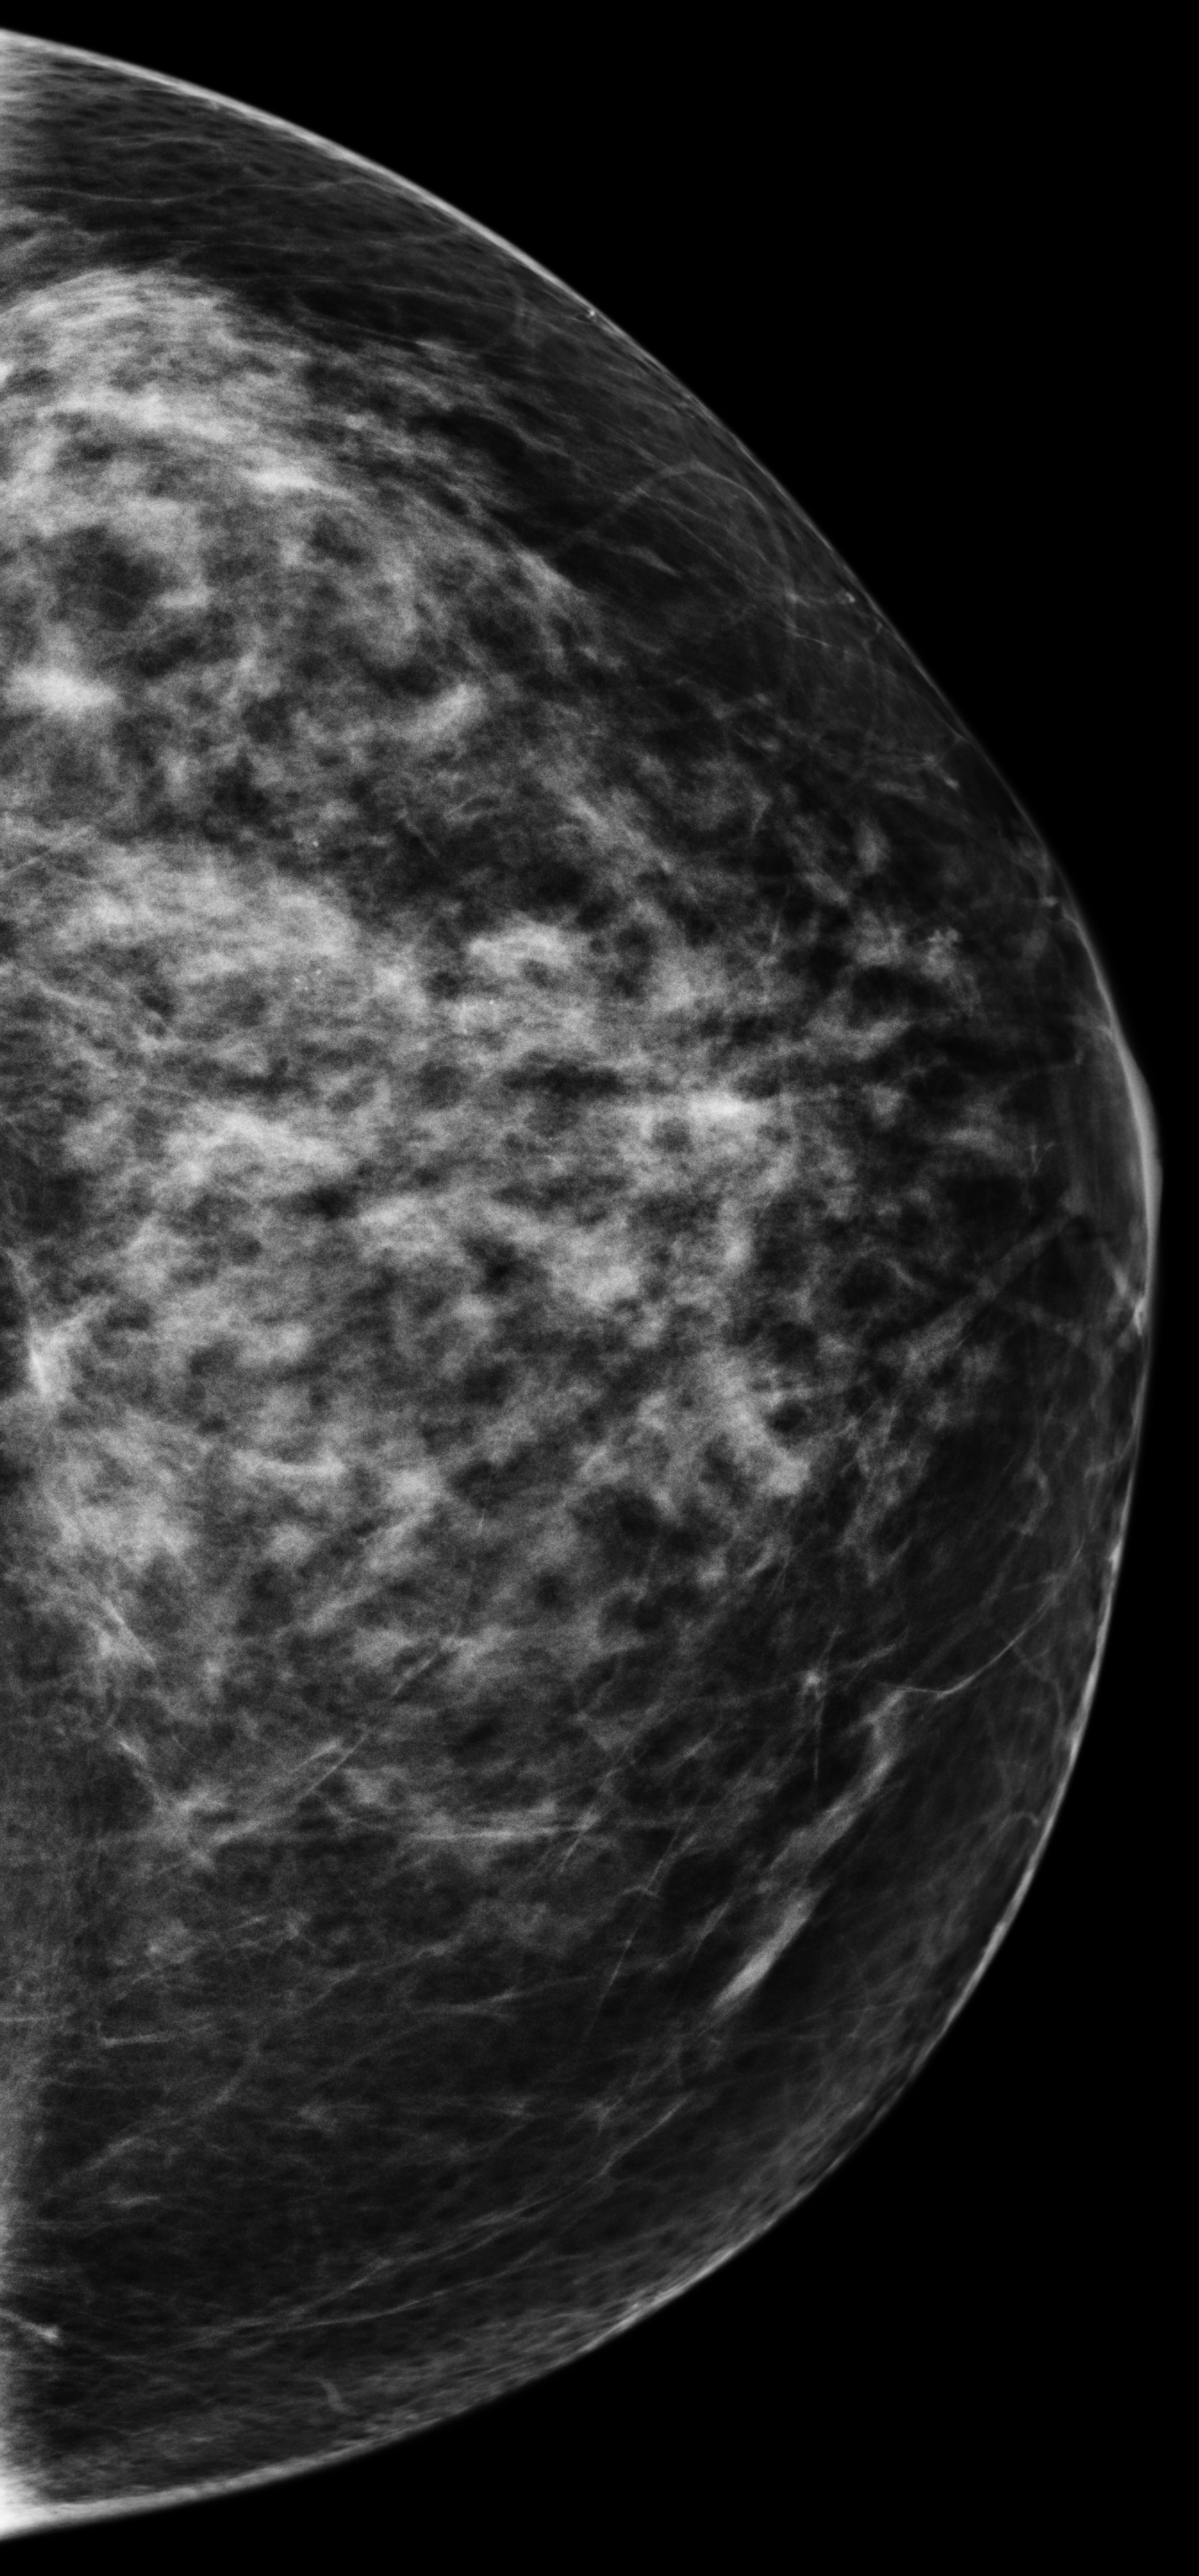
Examination: mammography. Left breast, CC view.
The image comes from a Hologic system.
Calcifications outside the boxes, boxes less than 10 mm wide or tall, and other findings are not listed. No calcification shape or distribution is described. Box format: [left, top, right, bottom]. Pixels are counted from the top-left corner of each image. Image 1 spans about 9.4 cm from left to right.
Microcalcifications are marked in image 1 (one box): [294, 840, 616, 1096].
The box measures about 25 x 20 mm (width x height).
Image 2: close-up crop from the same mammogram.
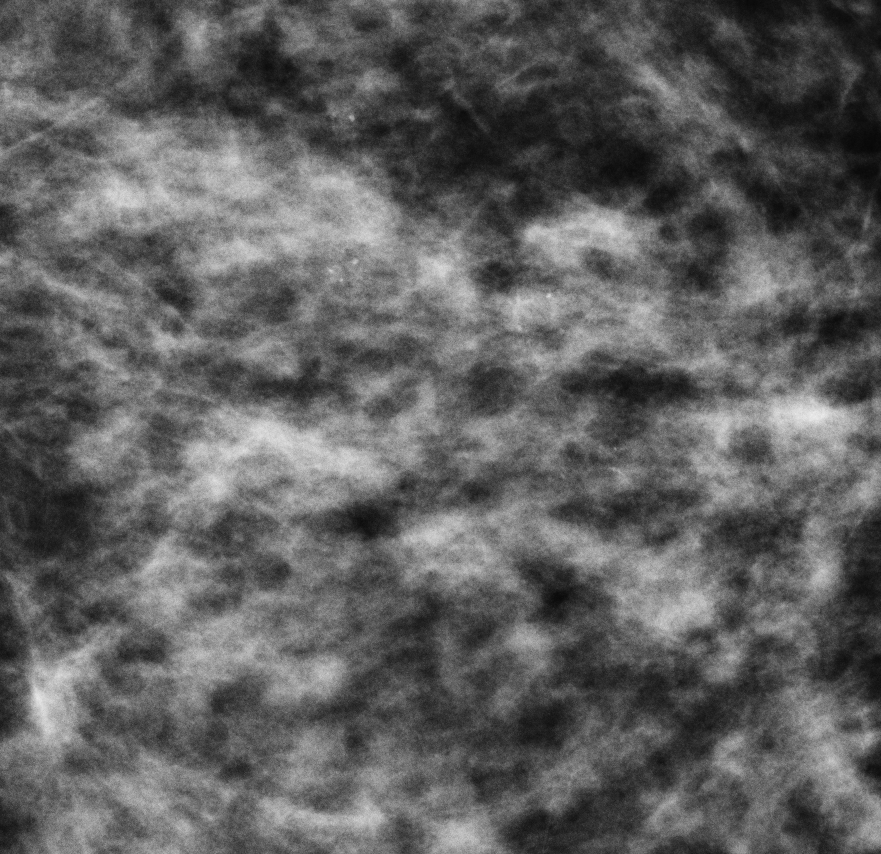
Within this crop (image 2) the box around the marked calcifications lies at [328, 114, 688, 401].